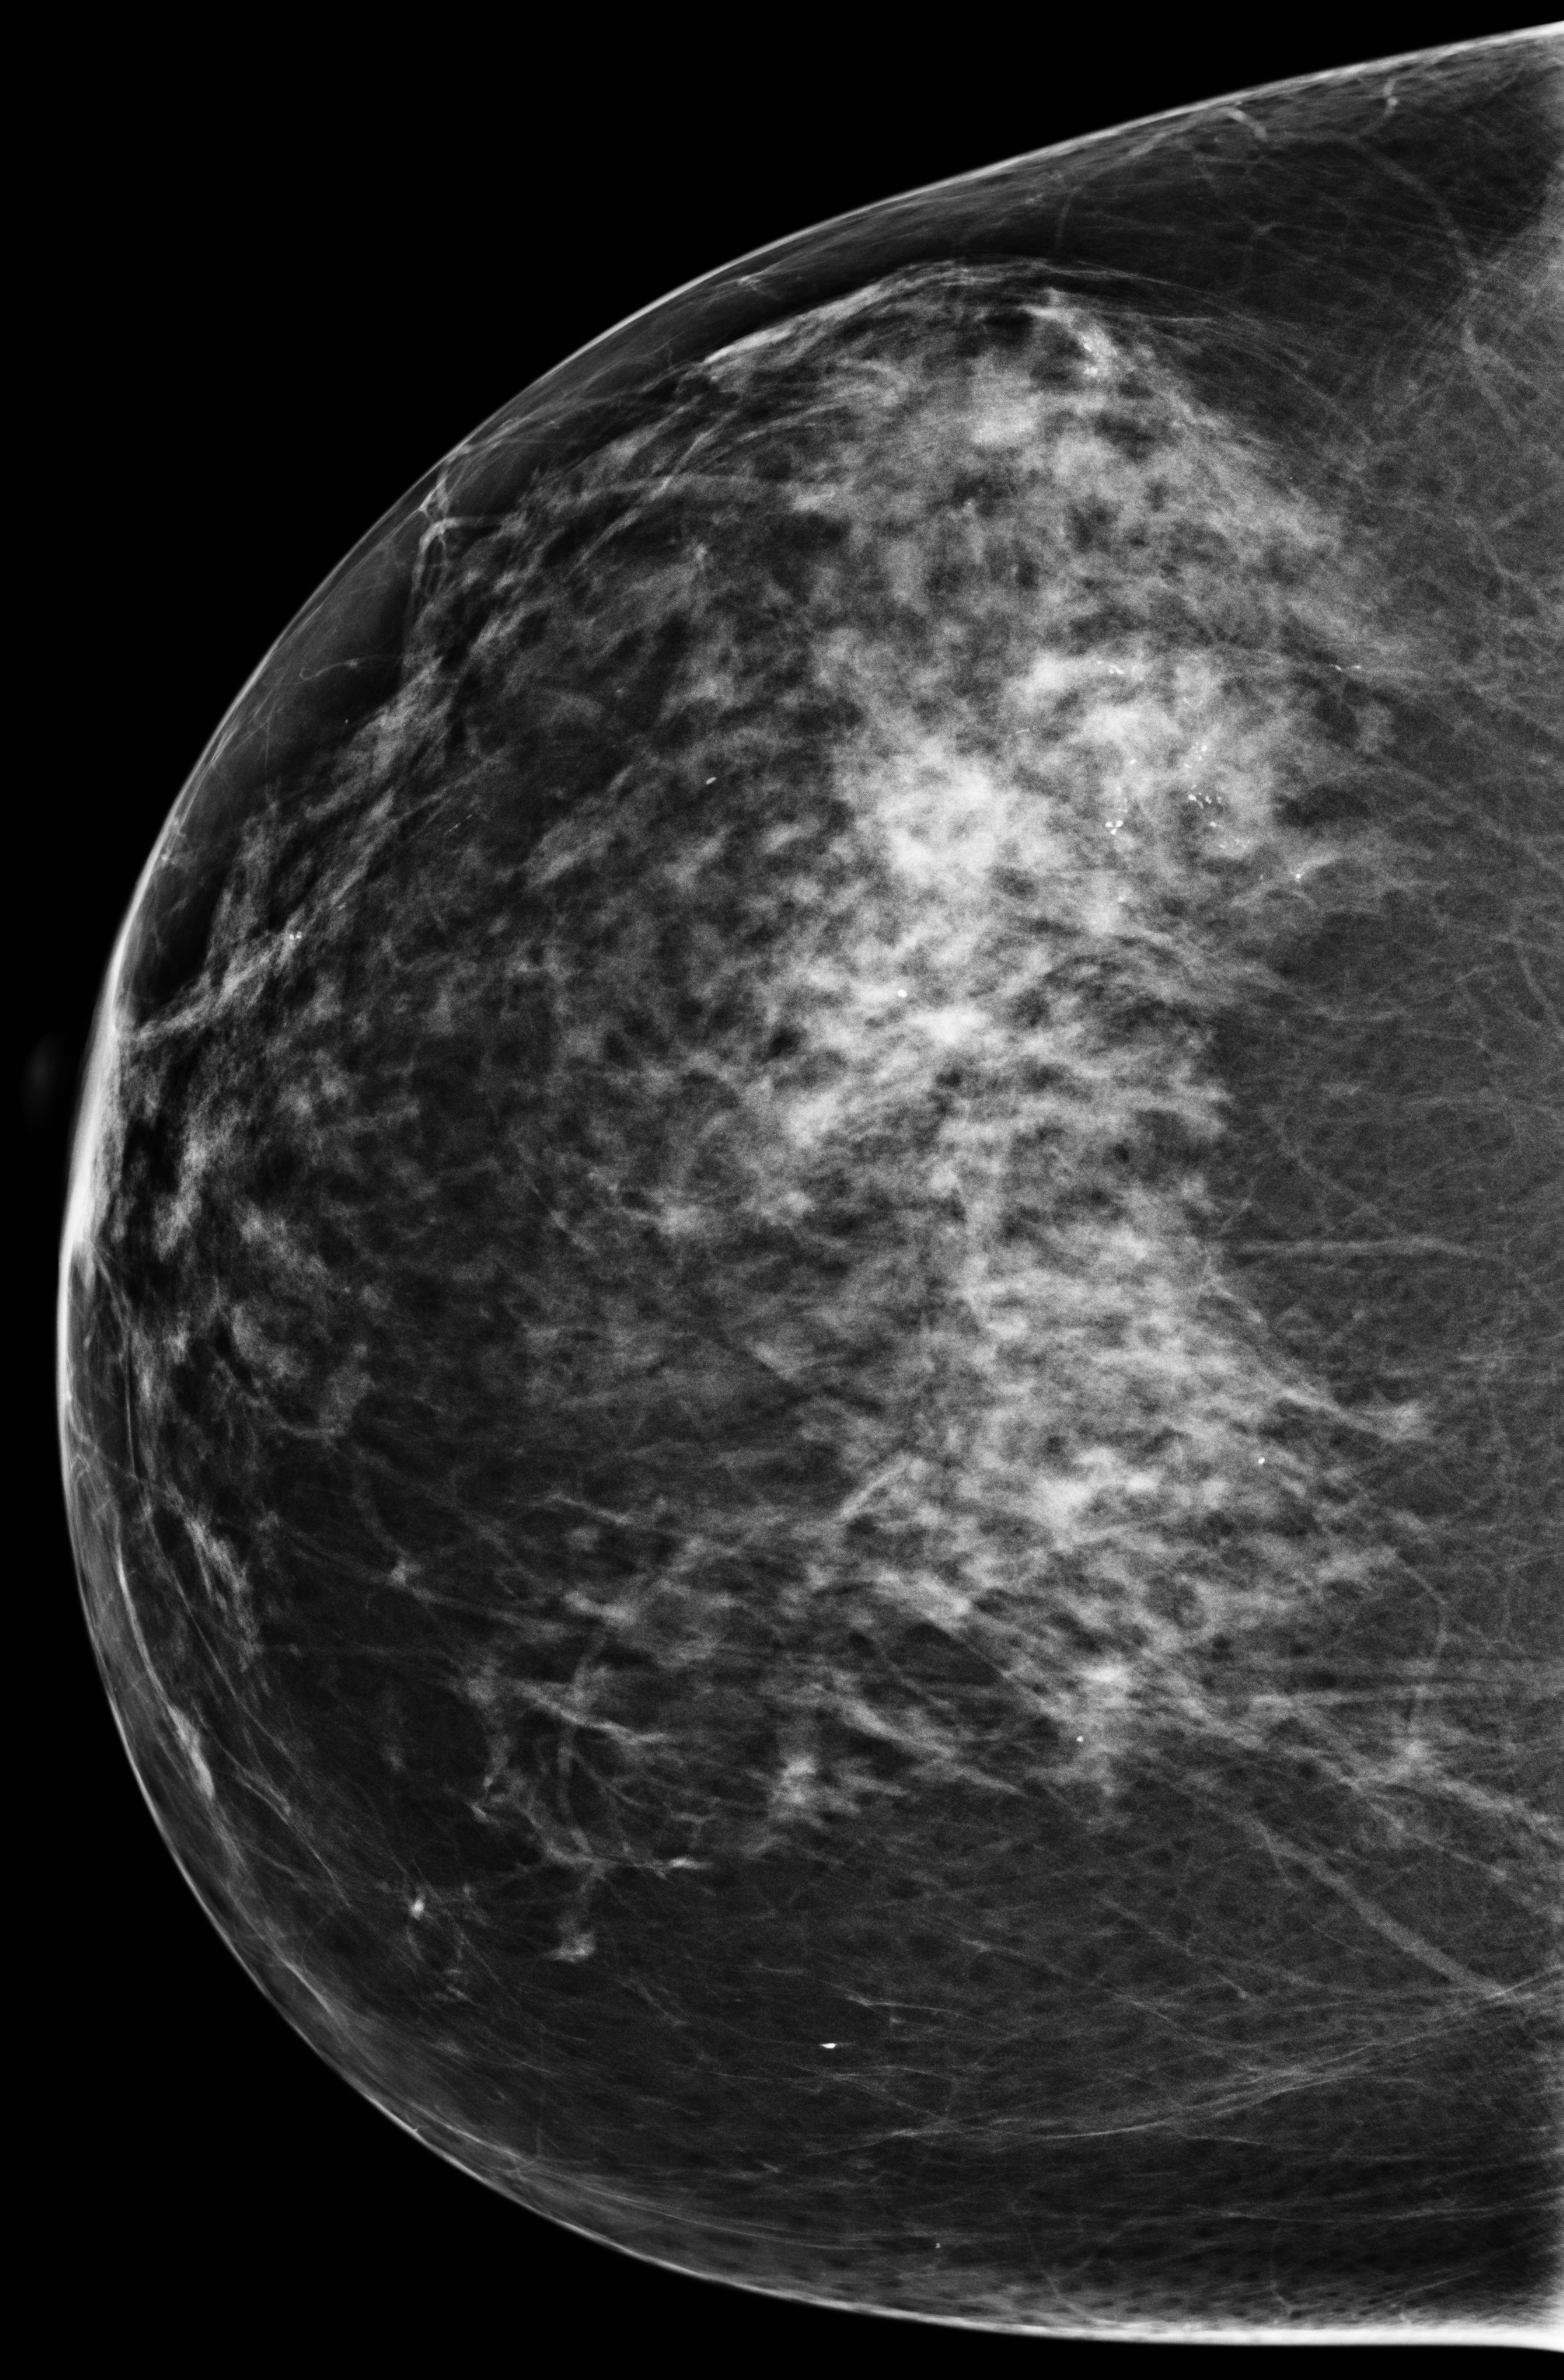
Examination: mammography. Right breast, craniocaudal view.
Mammography unit: Hologic.
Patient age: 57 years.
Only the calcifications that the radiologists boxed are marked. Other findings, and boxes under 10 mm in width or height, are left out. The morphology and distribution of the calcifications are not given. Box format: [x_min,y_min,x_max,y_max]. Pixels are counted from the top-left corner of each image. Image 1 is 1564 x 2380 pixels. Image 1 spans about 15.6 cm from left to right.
The radiologists marked calcifications in image 1: [1055,641,1371,908].
Size of the box: about 32 x 27 mm (width x height).
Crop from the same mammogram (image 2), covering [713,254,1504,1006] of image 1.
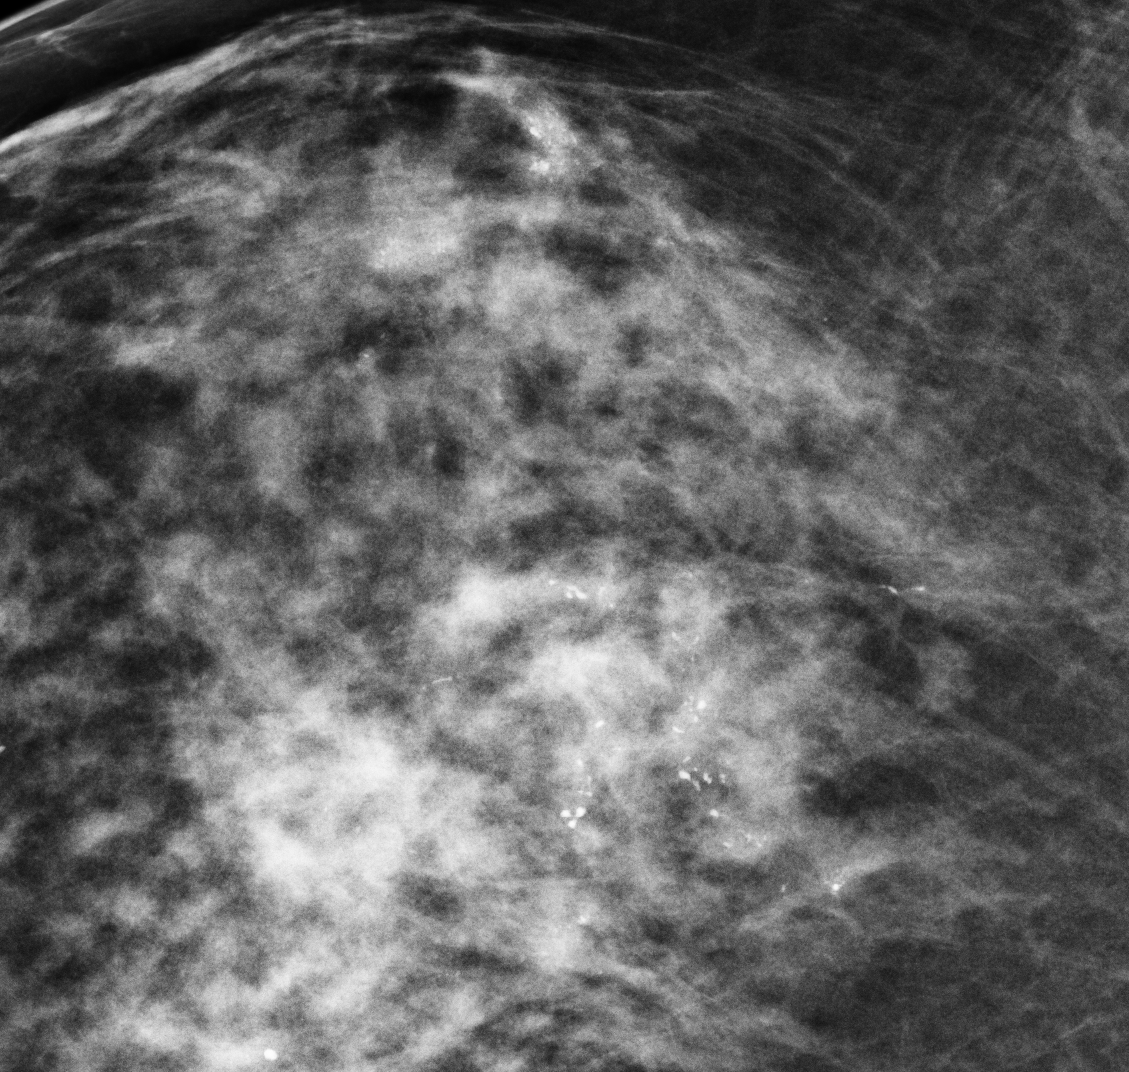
The marked calcifications lie within [488,552,940,933] in image 2.